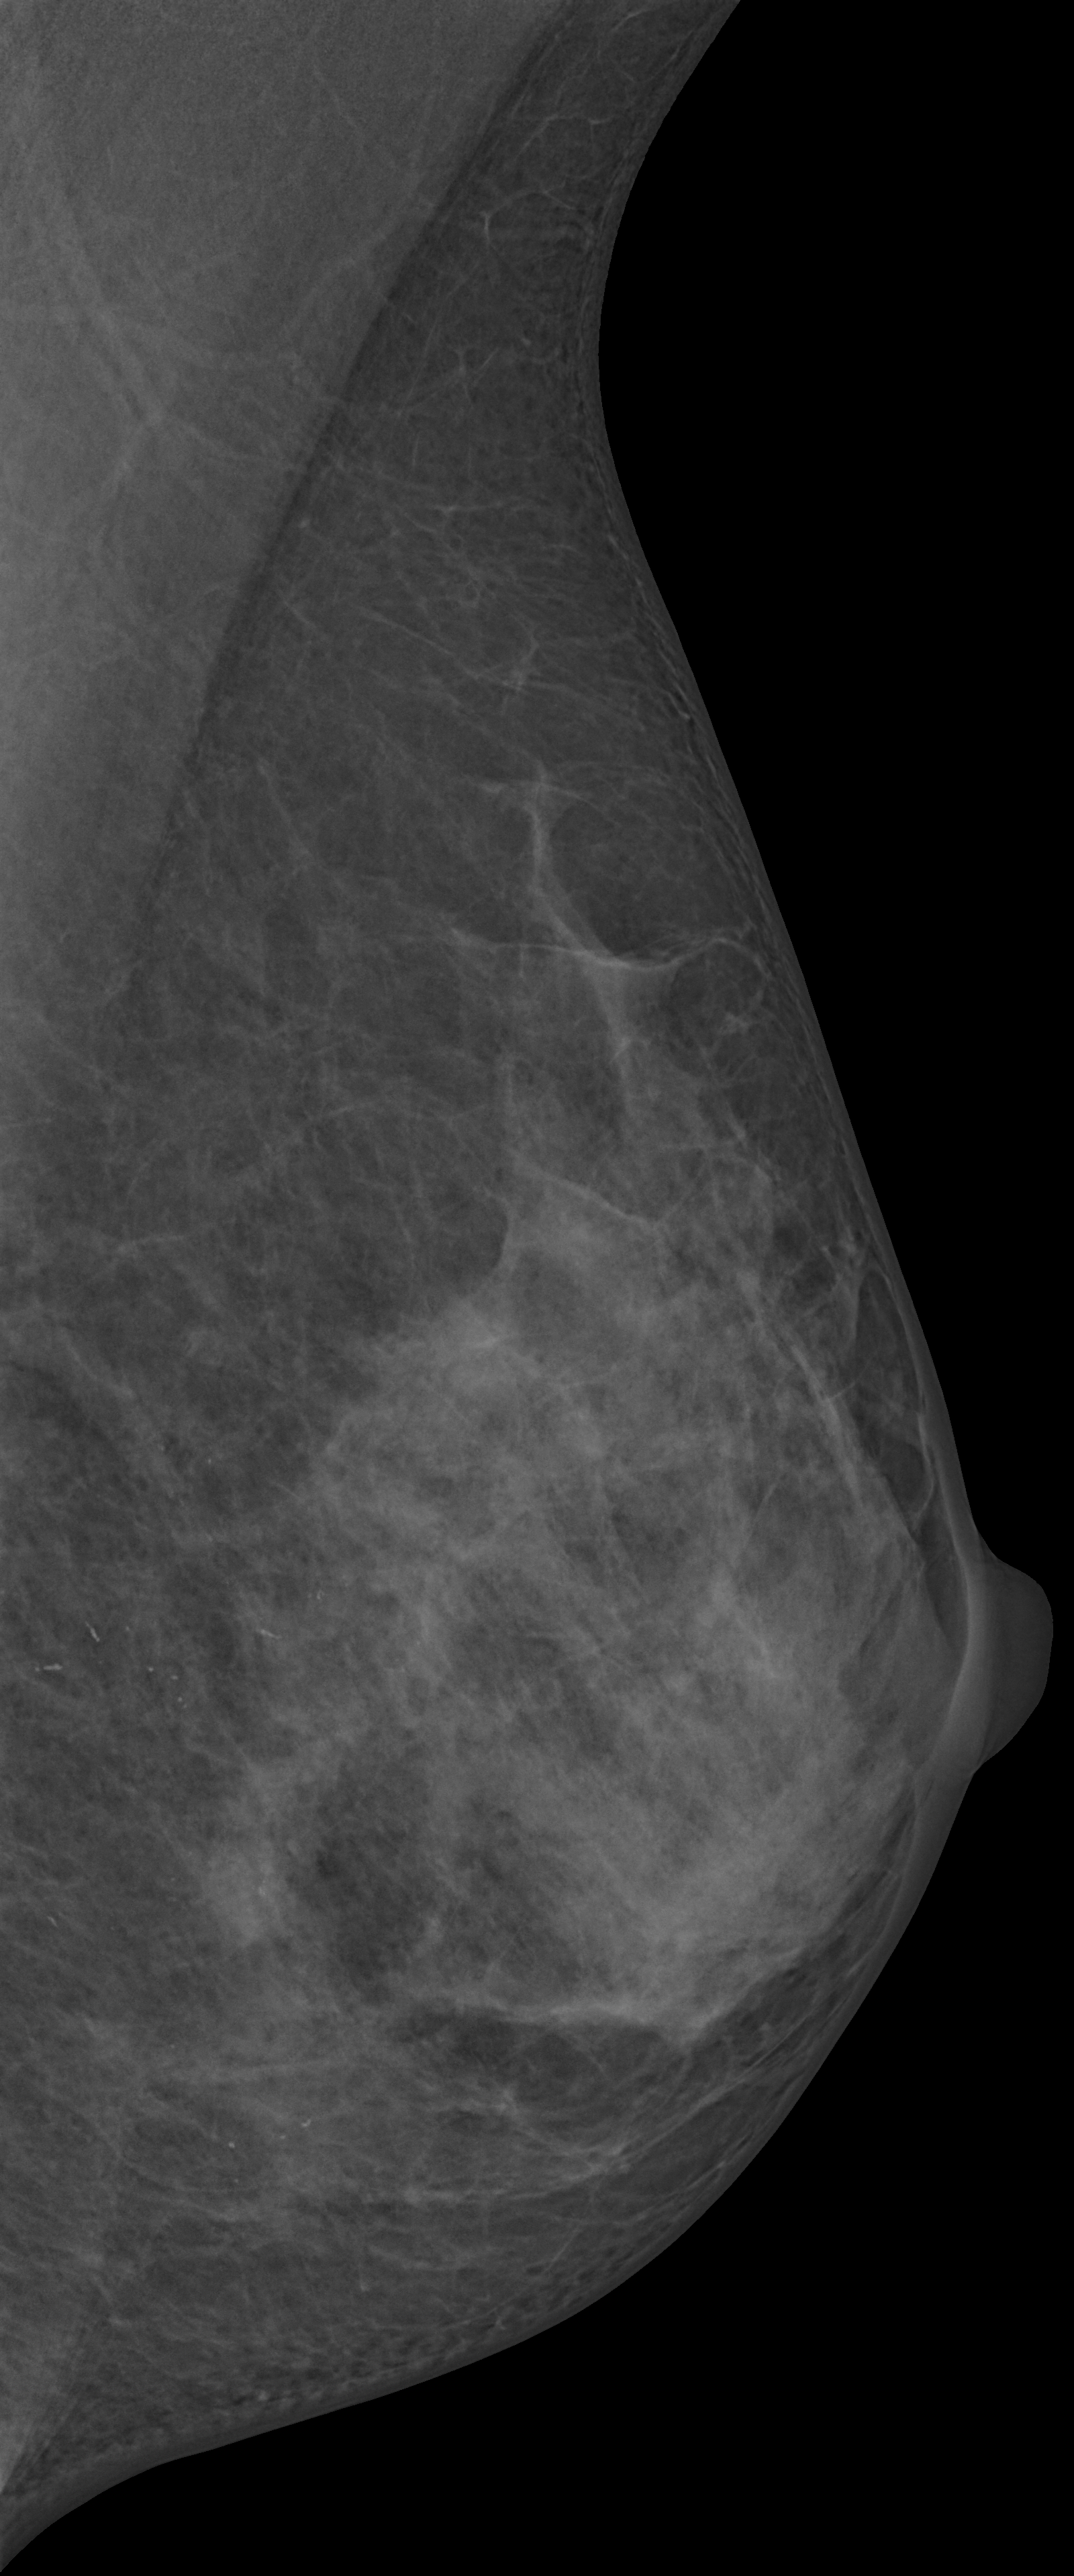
Mammogram of the left breast, mediolateral oblique view.
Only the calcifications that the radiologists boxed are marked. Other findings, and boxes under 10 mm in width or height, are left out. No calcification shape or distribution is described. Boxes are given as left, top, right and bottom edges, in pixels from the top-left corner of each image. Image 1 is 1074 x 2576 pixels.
Marked microcalcifications in image 1: {"left": 13, "top": 1518, "right": 399, "bottom": 1761}
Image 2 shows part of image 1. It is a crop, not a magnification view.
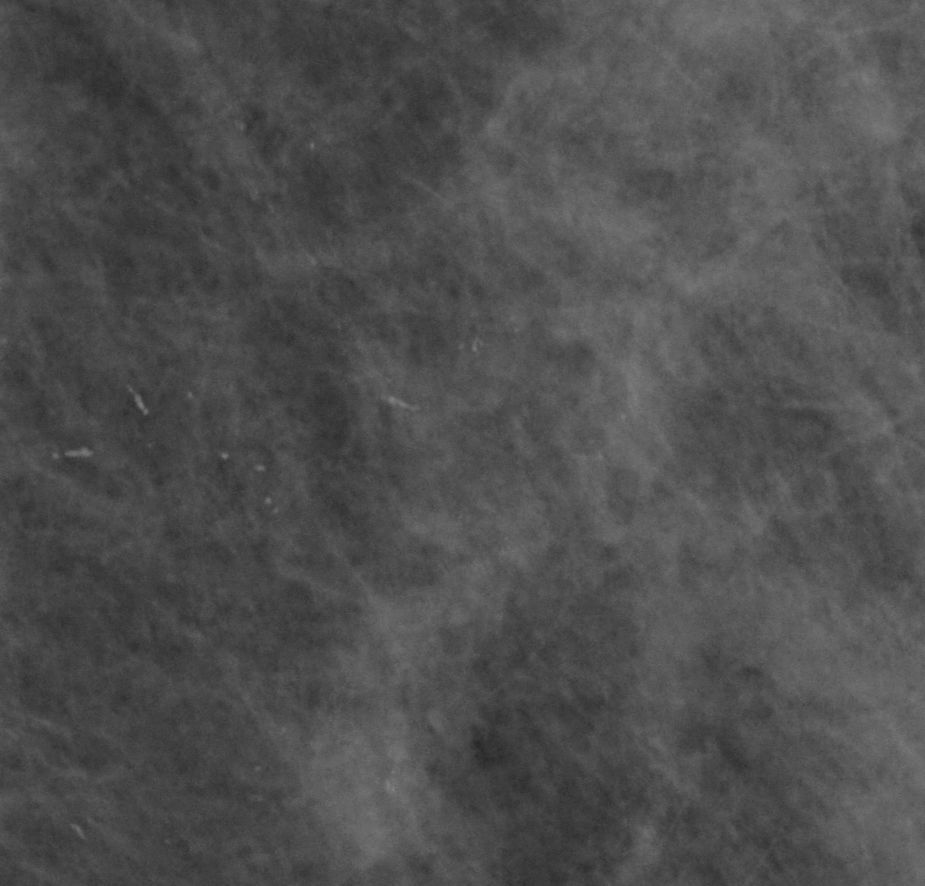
Marked microcalcifications in image 2: {"left": 19, "top": 231, "right": 595, "bottom": 593}